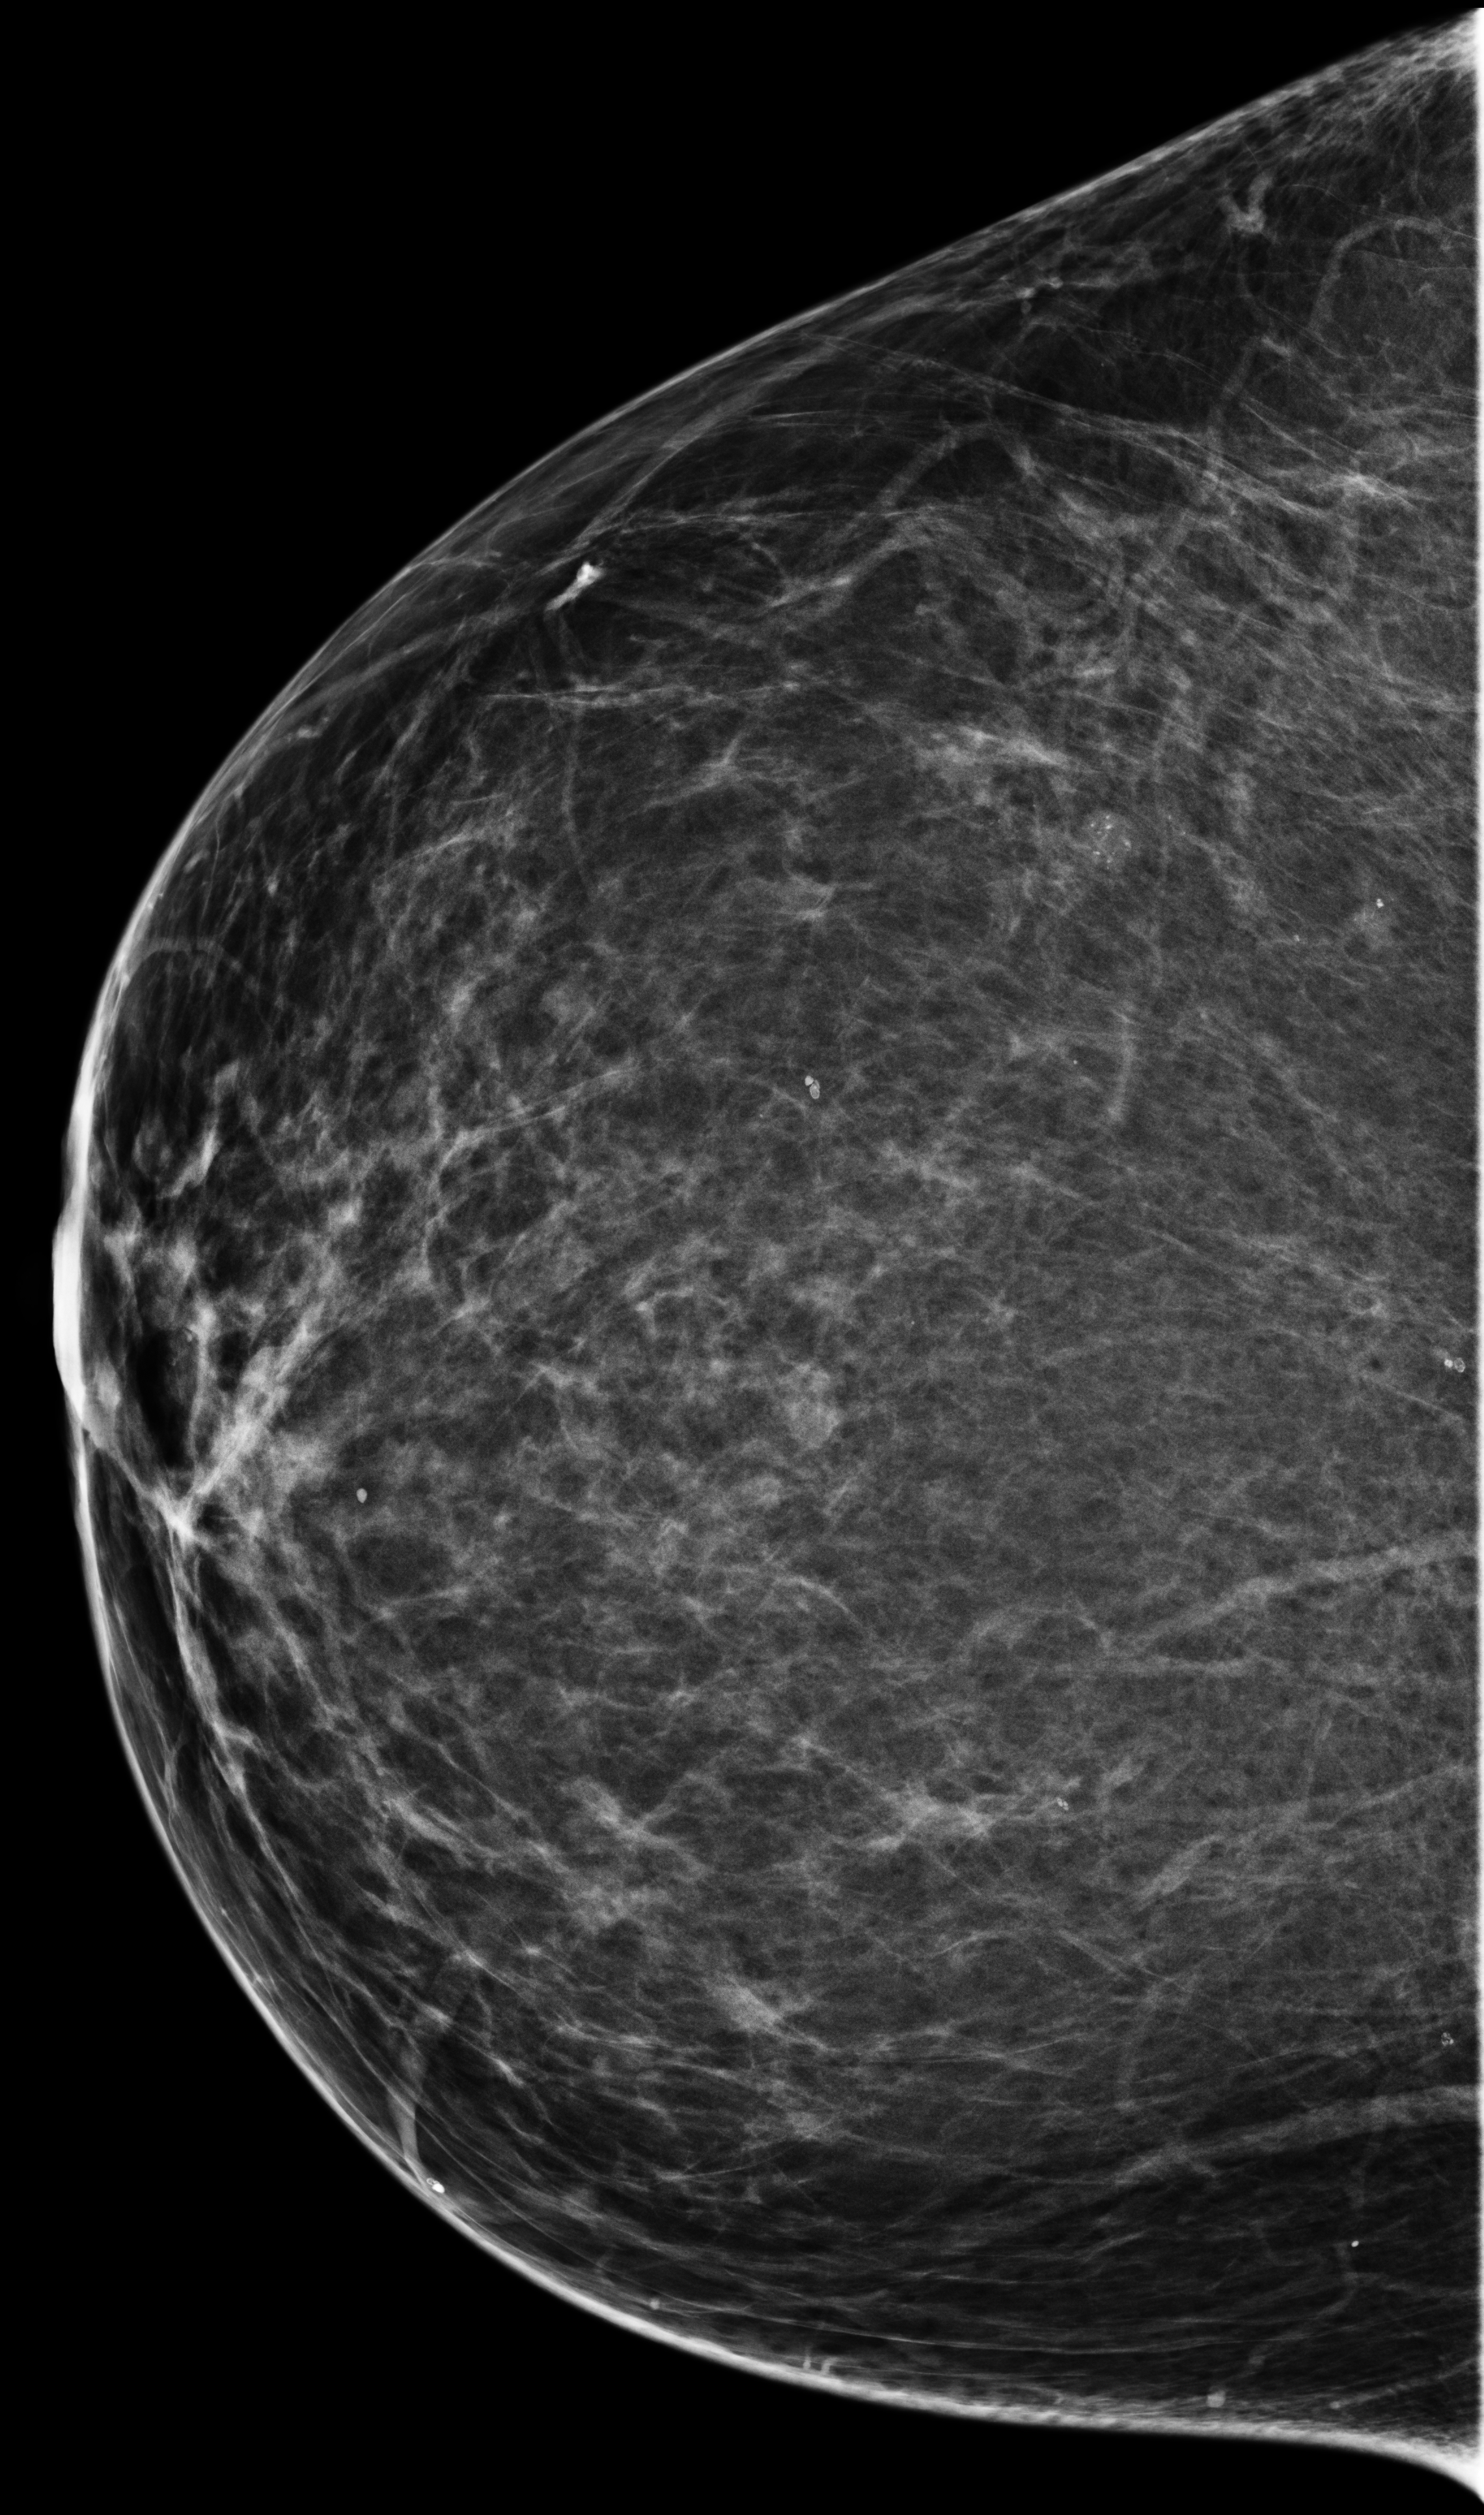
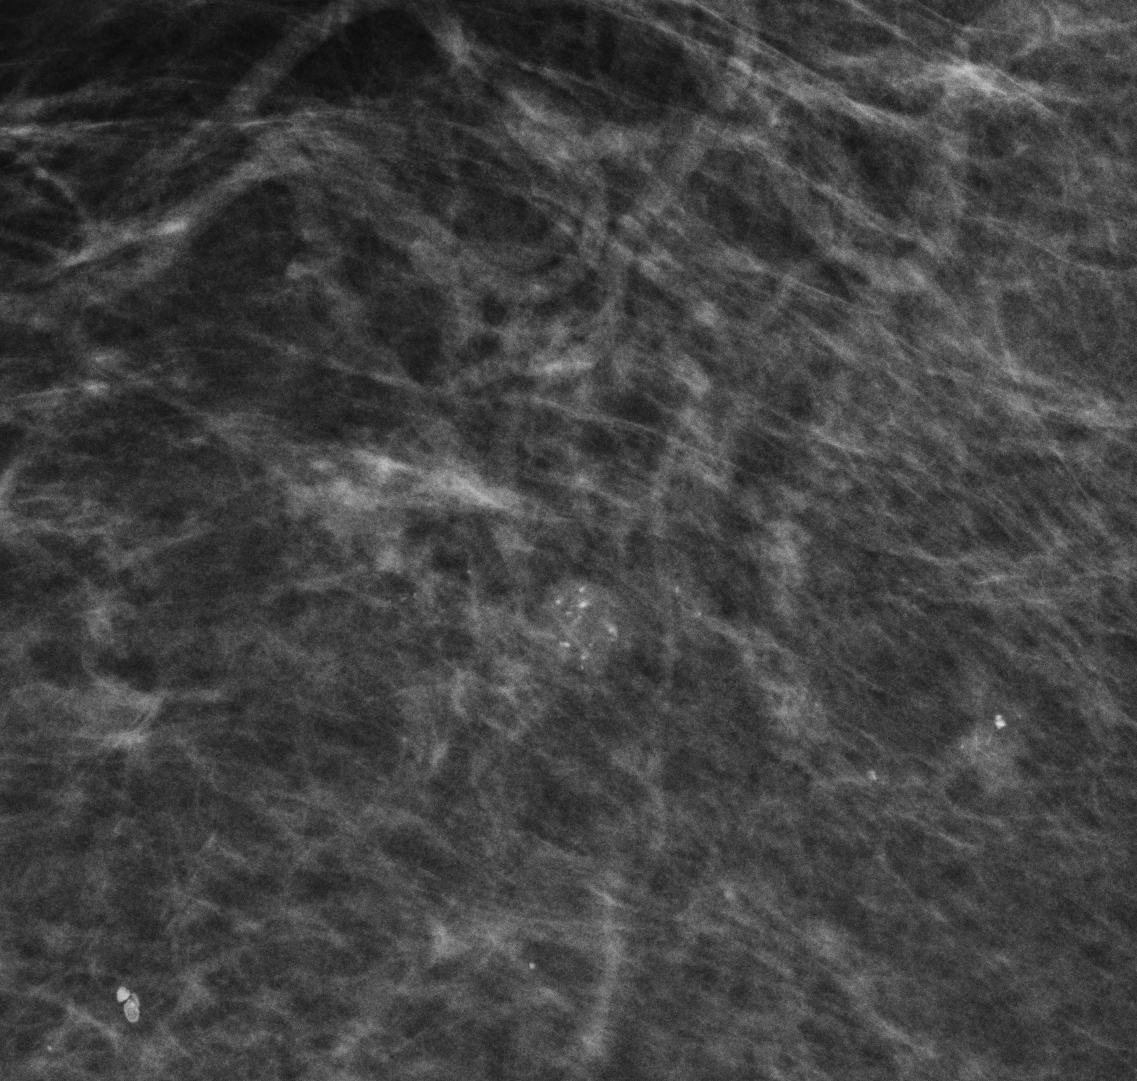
Mammogram of the right breast, craniocaudal (CC) view.
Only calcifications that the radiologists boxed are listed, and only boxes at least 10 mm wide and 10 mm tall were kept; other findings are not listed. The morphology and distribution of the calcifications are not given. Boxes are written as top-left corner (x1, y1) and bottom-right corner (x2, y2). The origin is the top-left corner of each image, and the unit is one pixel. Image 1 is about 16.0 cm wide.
Calcifications are marked in image 1 (one box): (x1=1076, y1=800, x2=1412, y2=977).
Size of the box: about 36 x 19 mm (width x height).
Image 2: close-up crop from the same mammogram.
The radiologists marked calcifications in image 2: (x1=533, y1=563, x2=1050, y2=835).